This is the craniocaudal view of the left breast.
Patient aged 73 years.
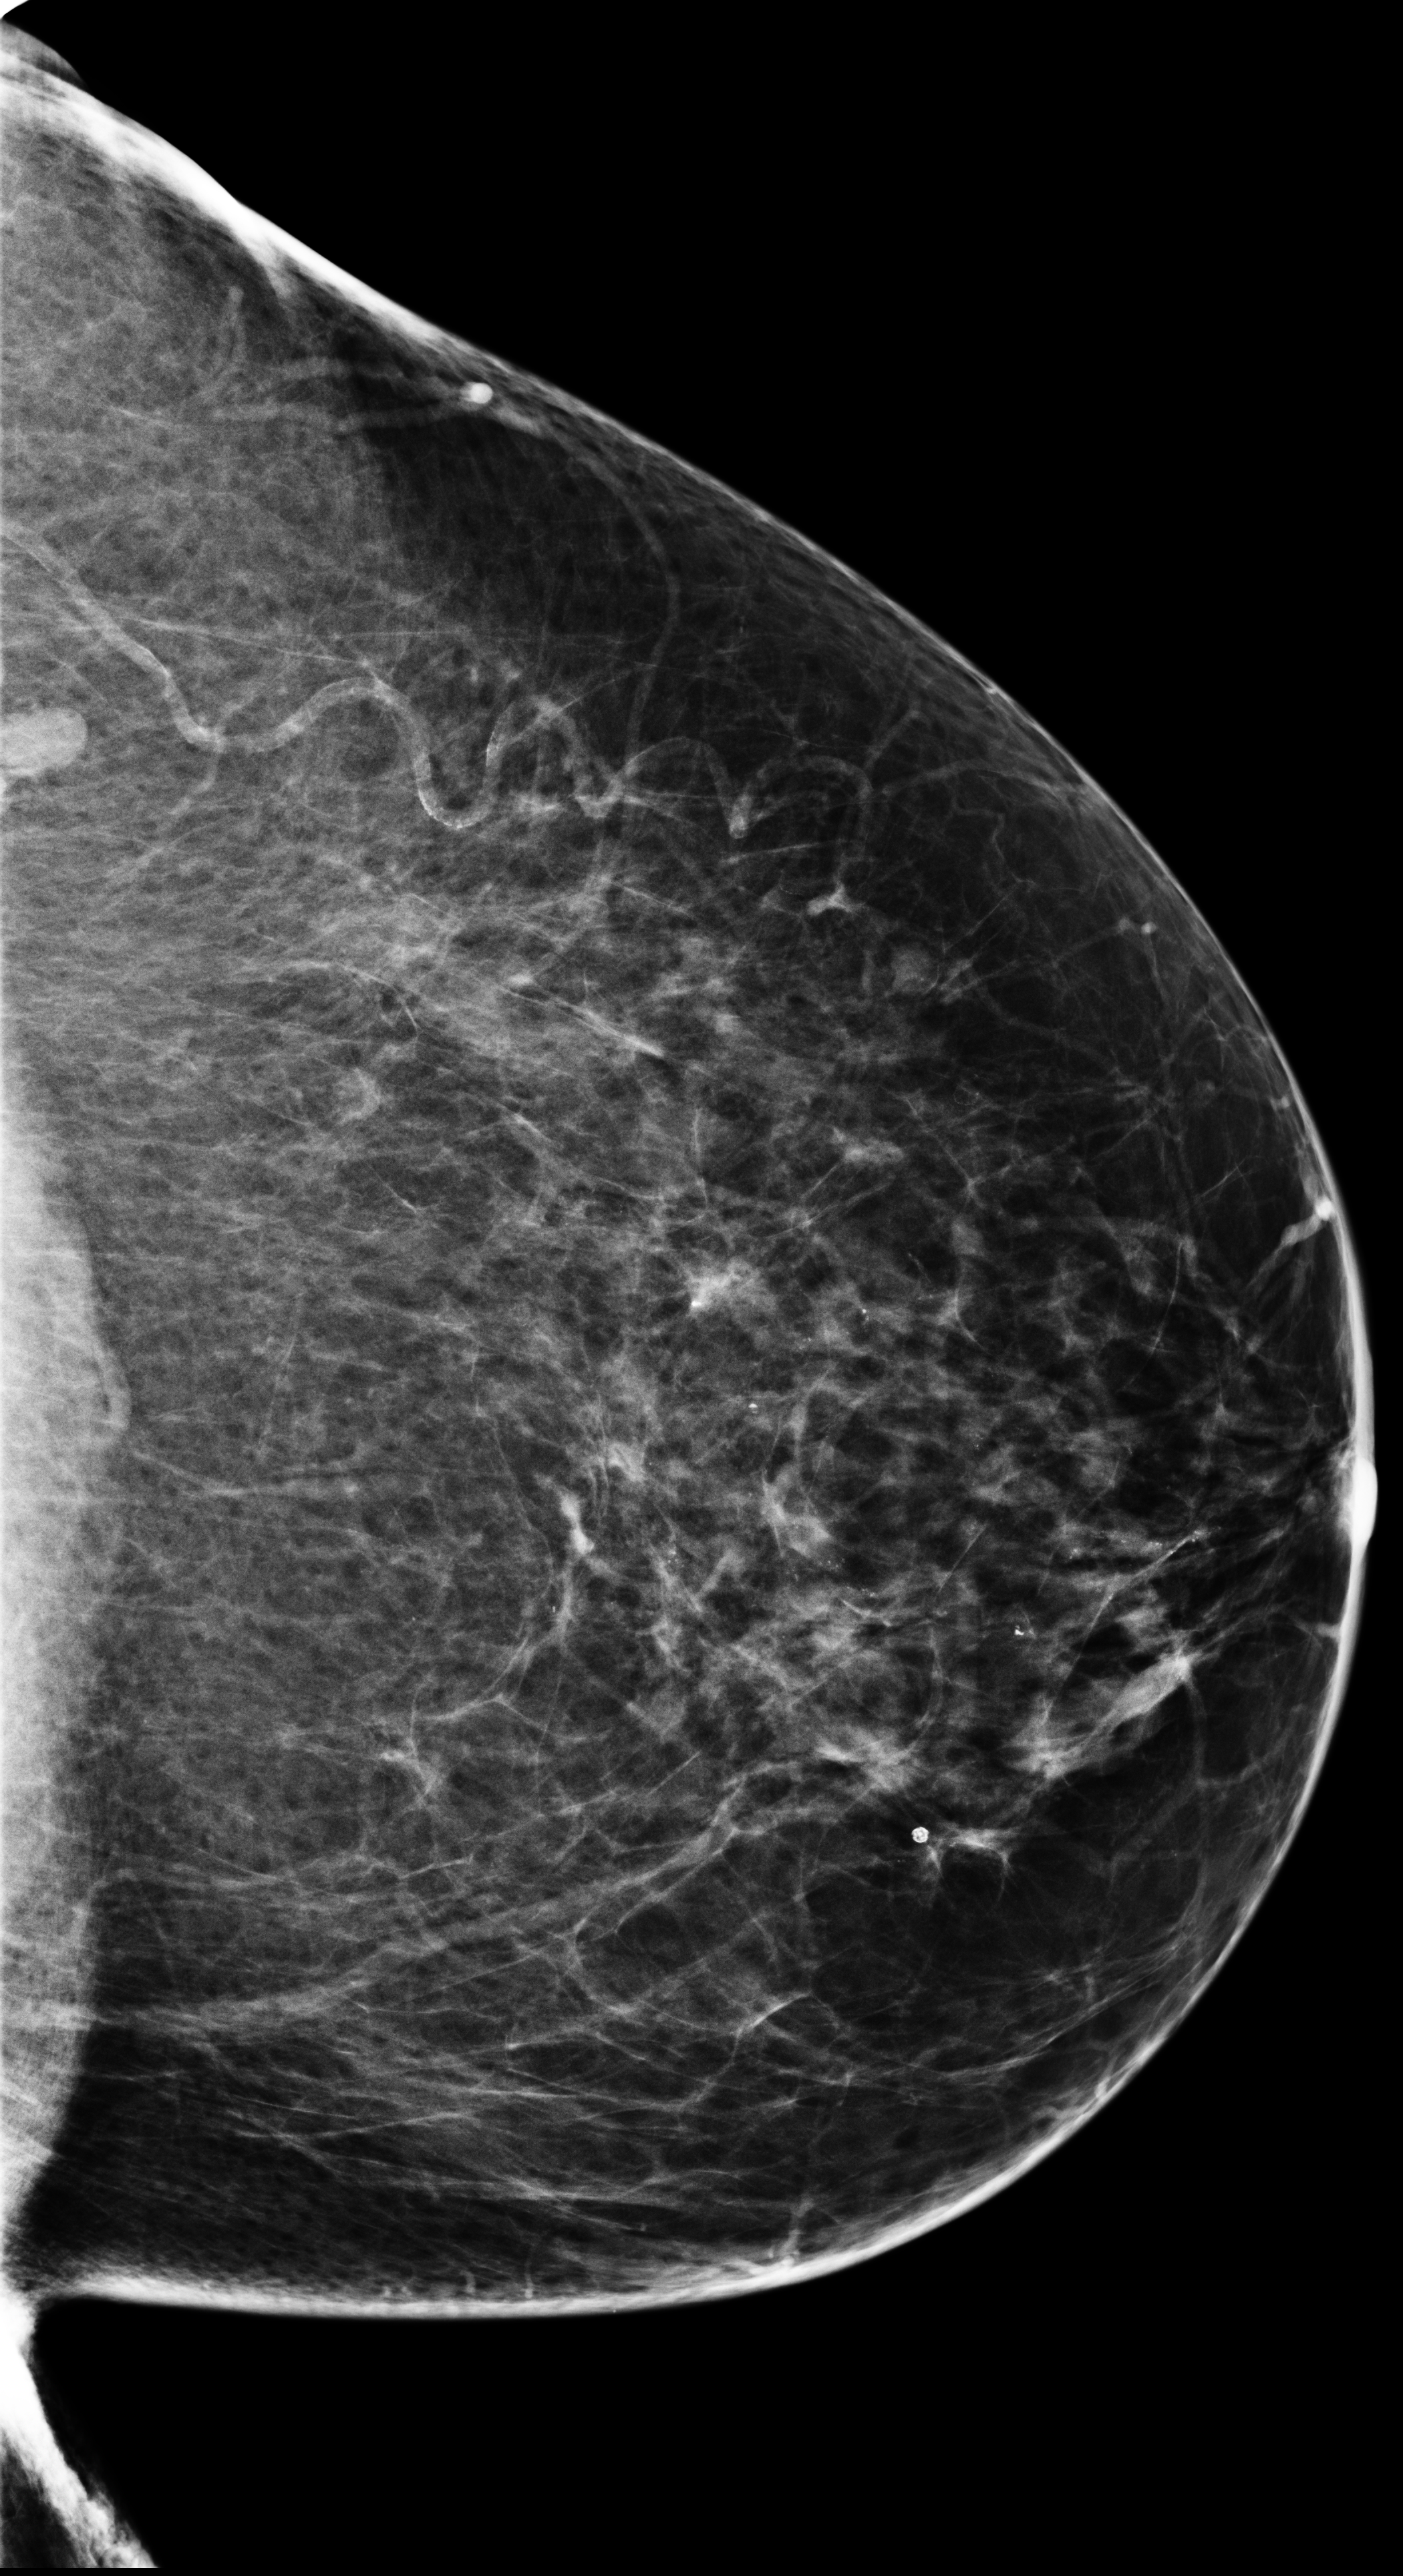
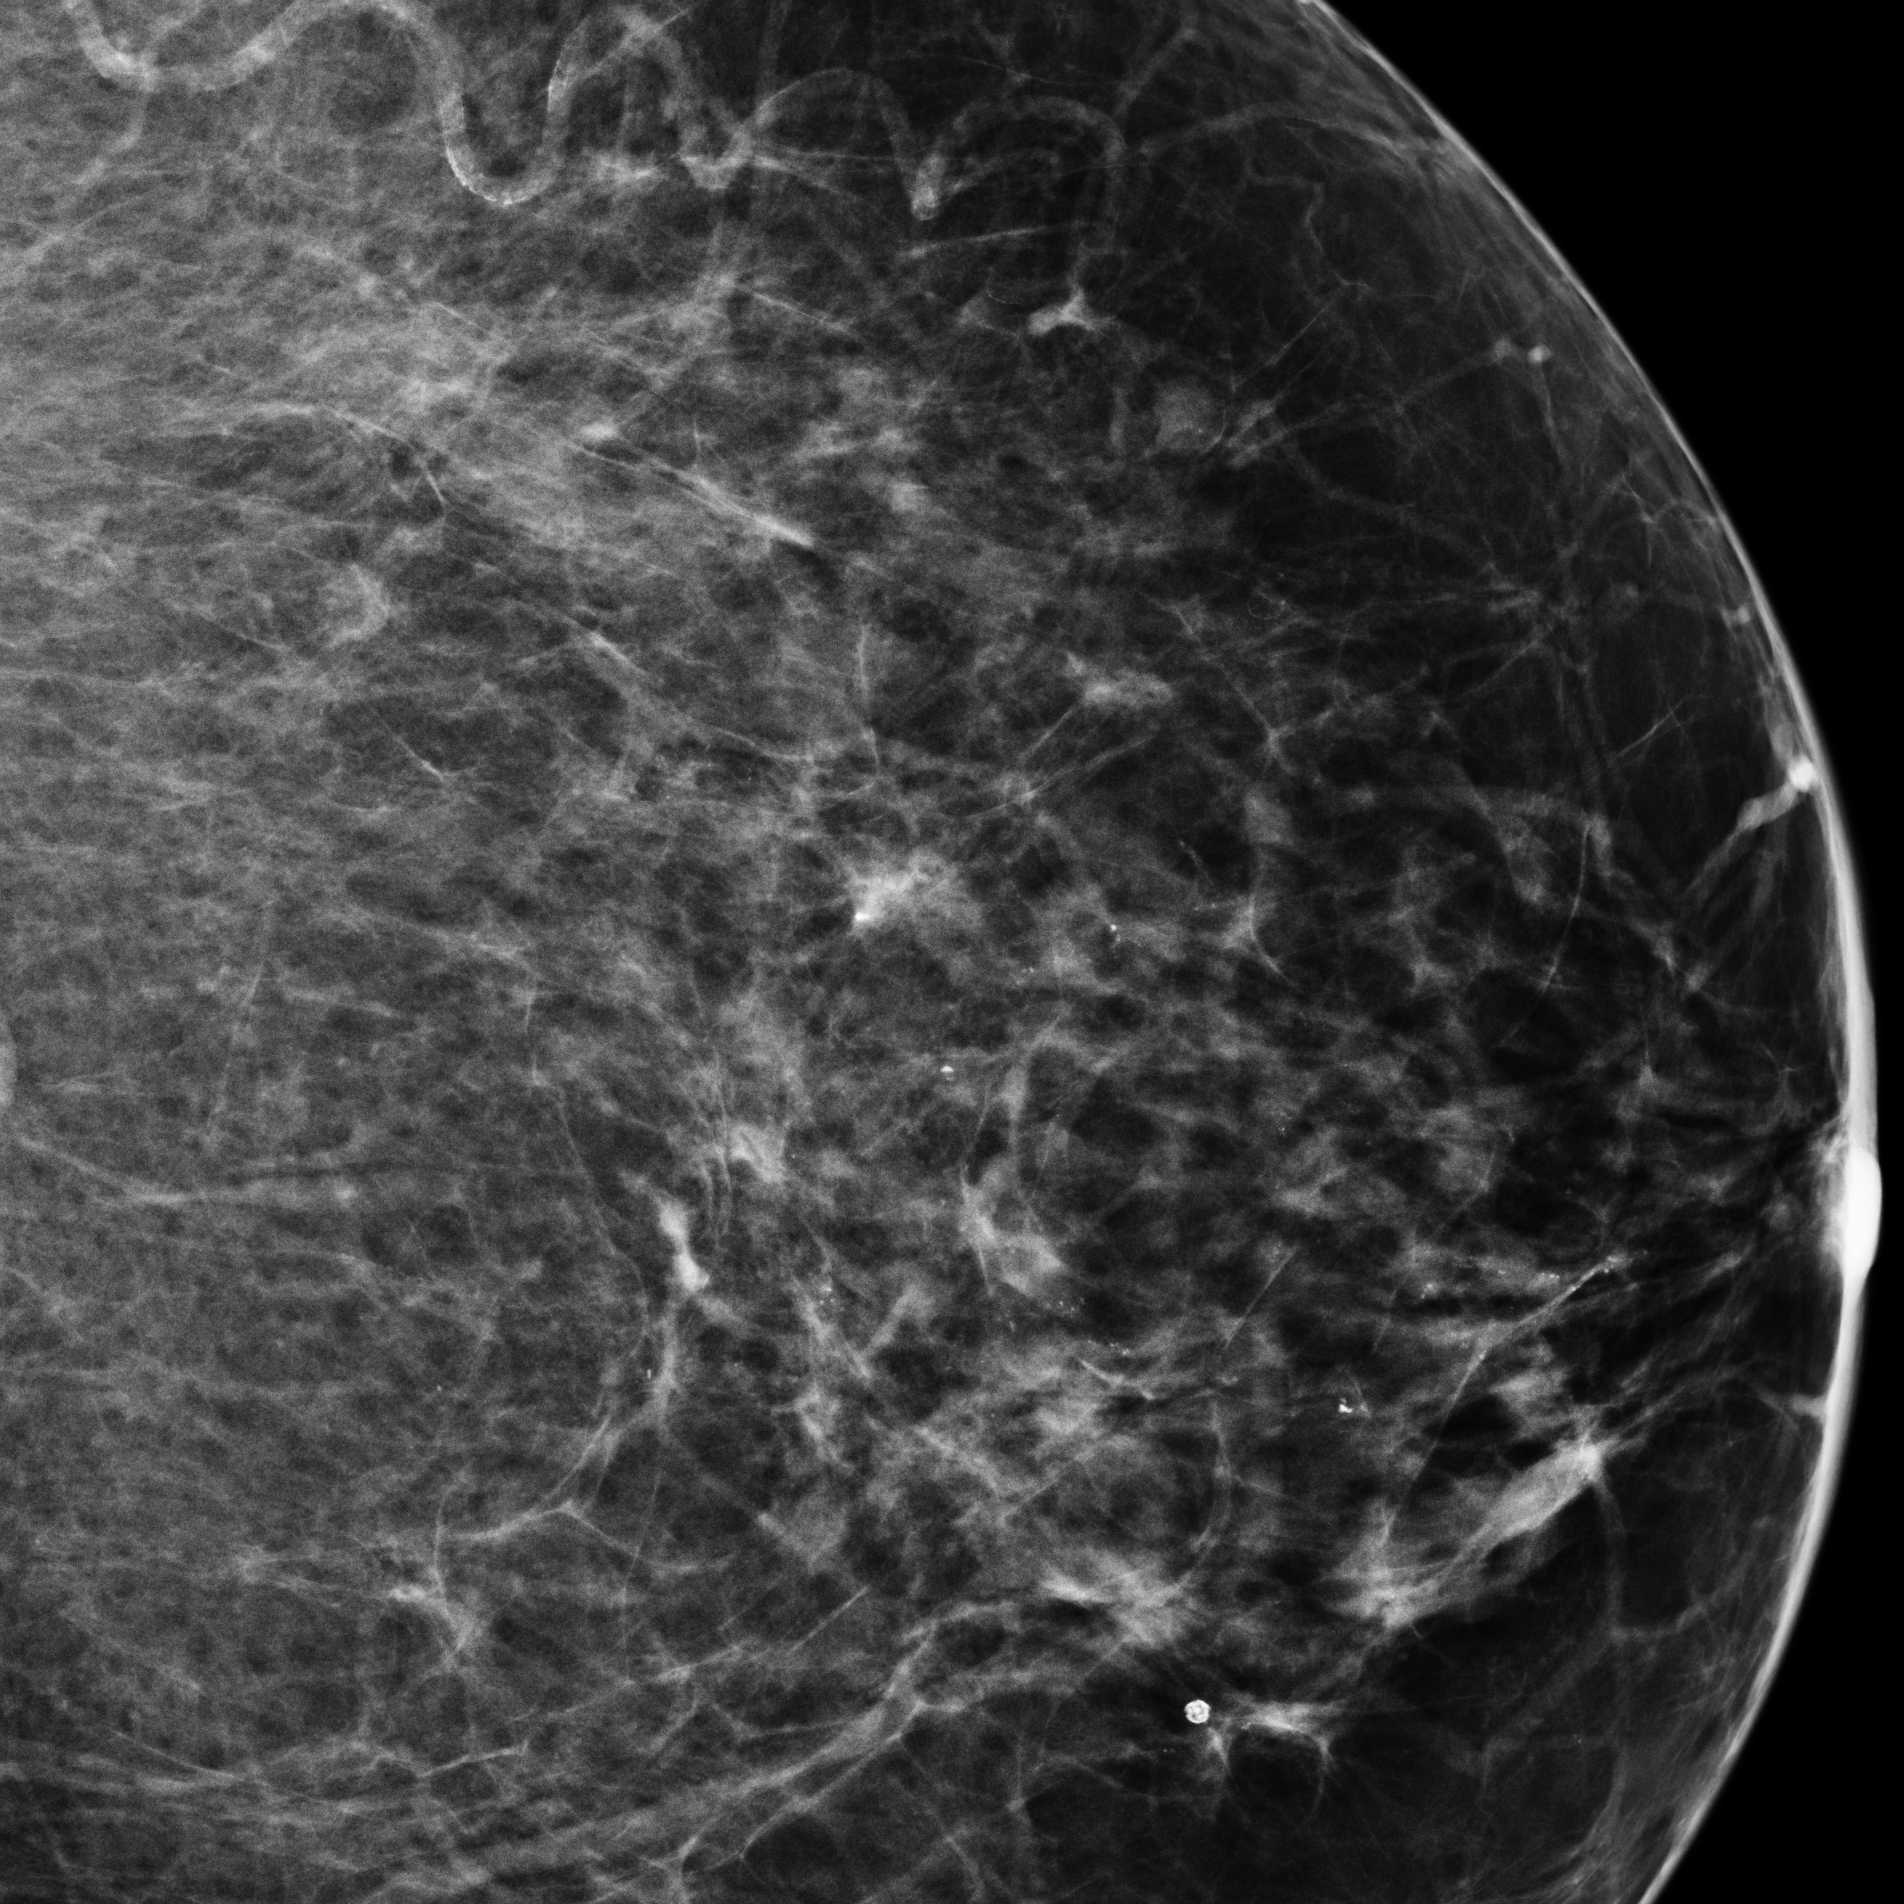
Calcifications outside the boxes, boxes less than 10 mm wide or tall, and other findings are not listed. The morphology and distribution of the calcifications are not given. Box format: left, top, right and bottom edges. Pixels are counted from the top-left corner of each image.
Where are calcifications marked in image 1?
Marked in image 1: microcalcifications, at {"left": 524, "top": 1303, "right": 1292, "bottom": 1617}.
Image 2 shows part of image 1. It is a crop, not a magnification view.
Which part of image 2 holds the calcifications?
Marked in image 2: microcalcifications, at {"left": 605, "top": 916, "right": 1754, "bottom": 1386}.